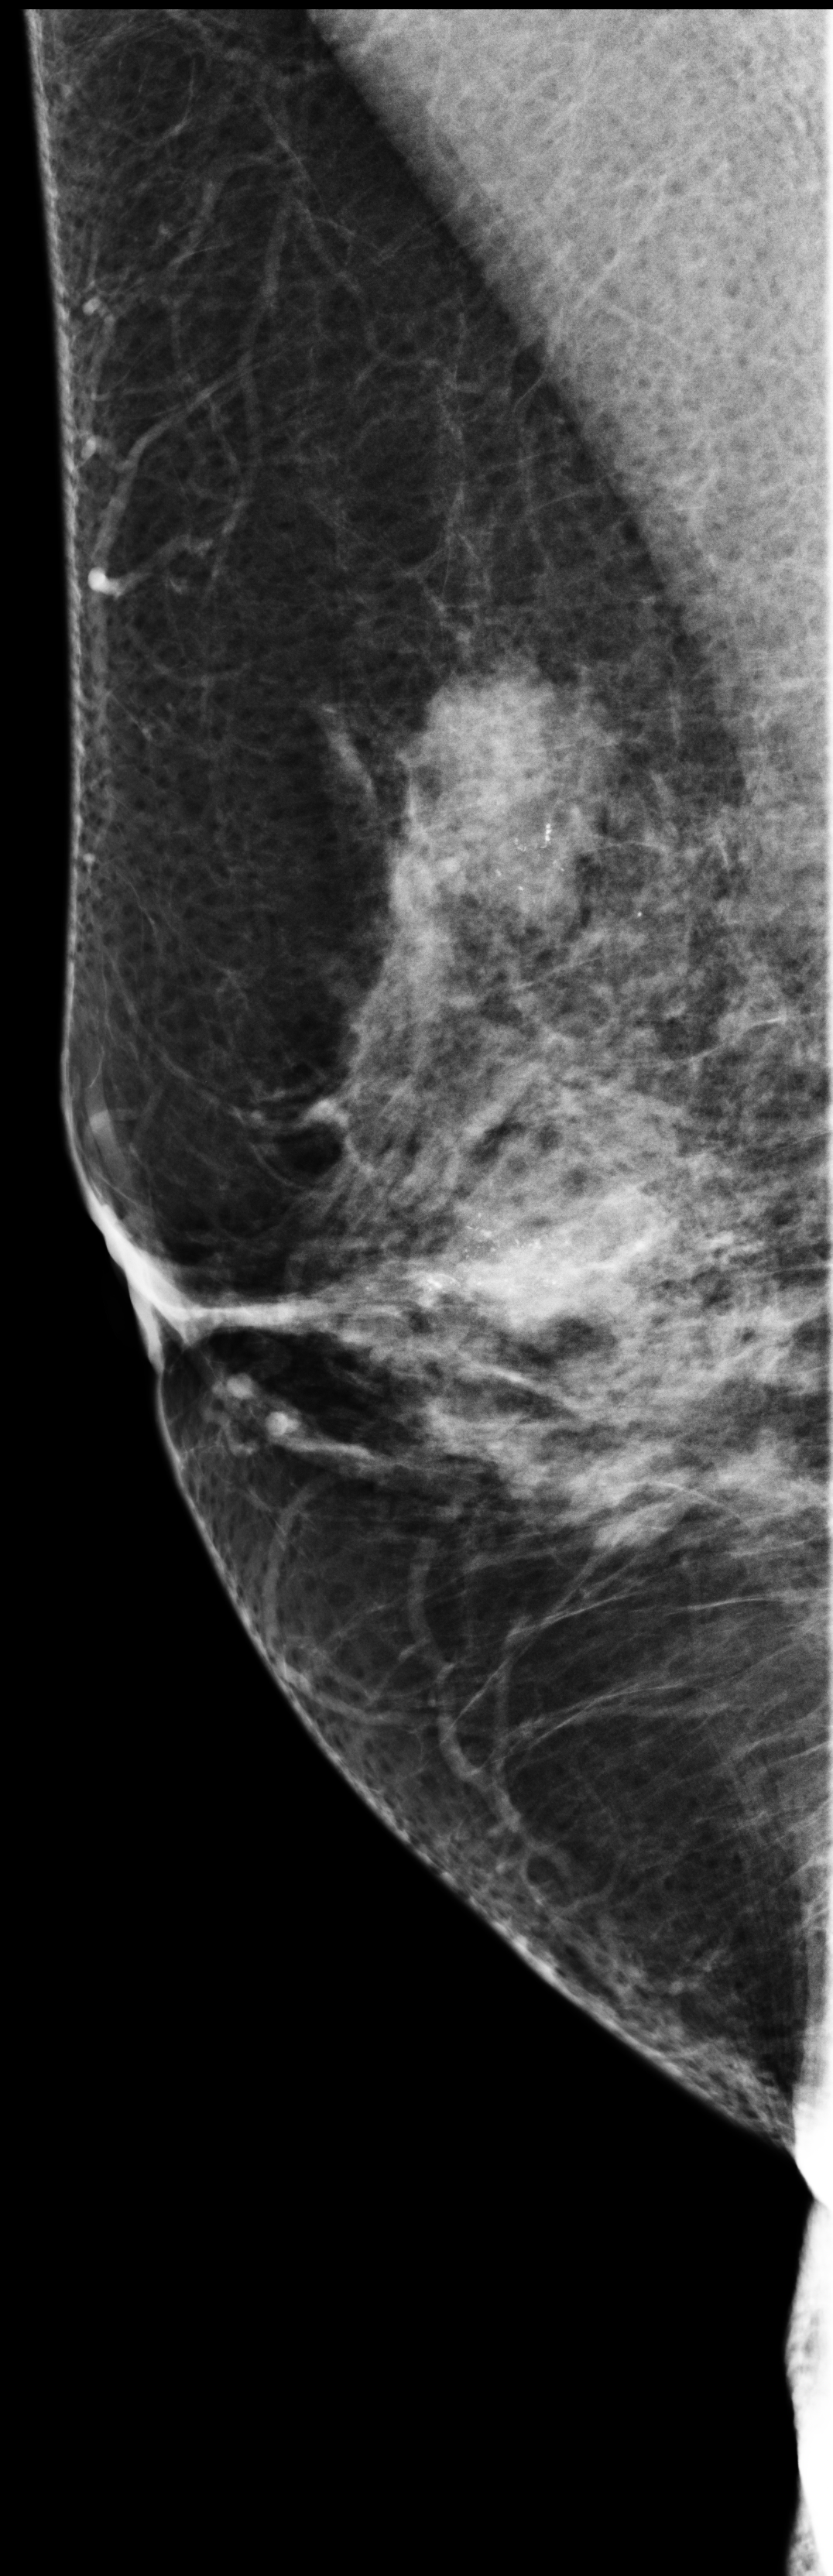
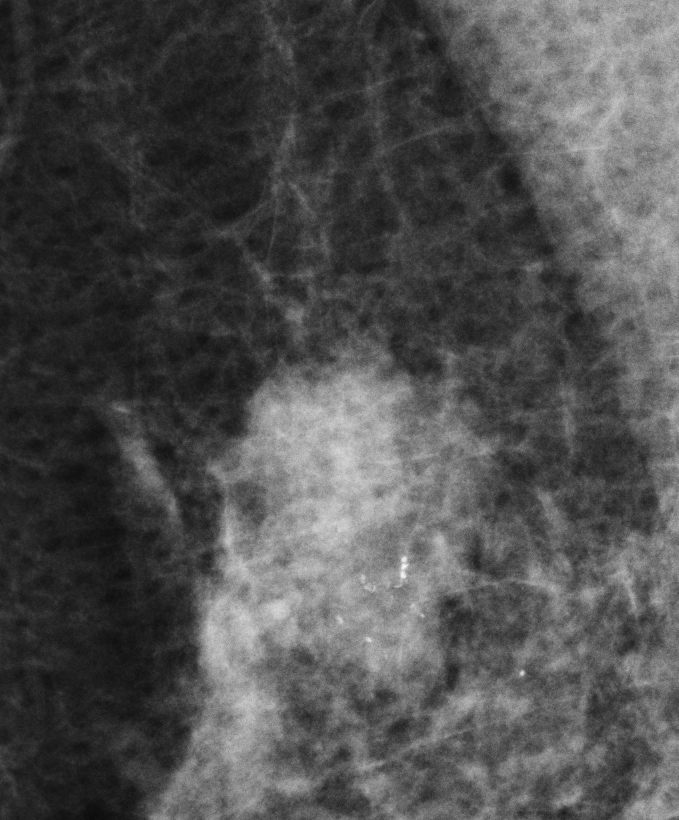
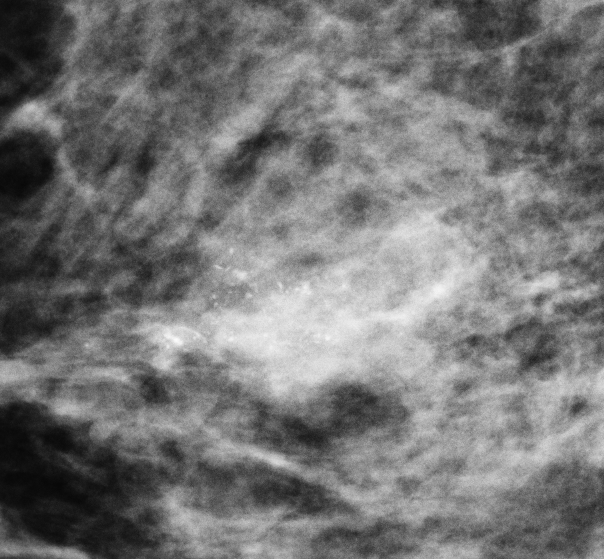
Digital mammography, right breast, mediolateral oblique (MLO) projection.
Acquired on a Hologic unit.
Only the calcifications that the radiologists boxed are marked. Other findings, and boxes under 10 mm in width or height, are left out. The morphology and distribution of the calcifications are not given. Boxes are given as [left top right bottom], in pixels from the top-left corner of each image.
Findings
Marked in image 1: microcalcifications, at [390 677 615 941] and [441 1217 648 1331].
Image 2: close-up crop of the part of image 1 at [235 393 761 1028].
Within this crop (image 2) the box around the marked calcifications lies at [200 367 491 708].
Image 2 contains the first of the boxes listed for image 1.
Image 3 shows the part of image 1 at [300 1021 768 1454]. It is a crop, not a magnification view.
The radiologists marked microcalcifications in image 3: [182 253 449 401].
Image 3 contains the second of the boxes listed for image 1.